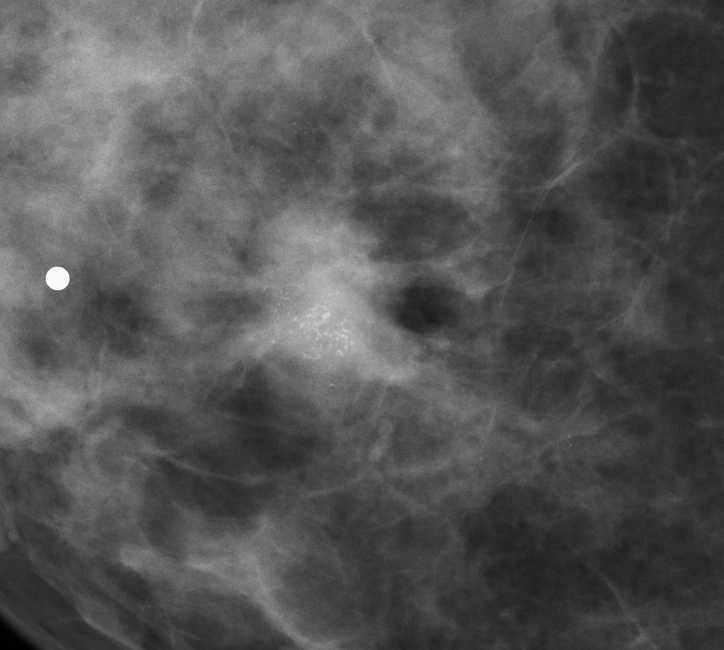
Cropped detail of a digital mammogram.
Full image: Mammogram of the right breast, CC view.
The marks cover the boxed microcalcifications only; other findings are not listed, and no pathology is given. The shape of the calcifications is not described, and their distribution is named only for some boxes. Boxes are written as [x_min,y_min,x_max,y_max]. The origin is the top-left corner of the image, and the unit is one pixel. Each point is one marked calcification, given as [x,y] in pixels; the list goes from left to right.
Marked cluster of microcalcifications: [236,261,386,402]
Number of individually marked calcifications: 27
Positions: [273,341]; [275,310]; [278,304]; [281,292]; [286,293]; [287,298]; [290,332]; [295,318]; [301,325]; [305,356]; [308,315]; [309,357]; [316,339]; [319,356]; [326,333]; [327,314]; [329,346]; [330,335]; [331,384]; [337,293]; [337,333]; [340,352]; [344,321]; [344,336]; [345,330]; [345,346]; [352,343]